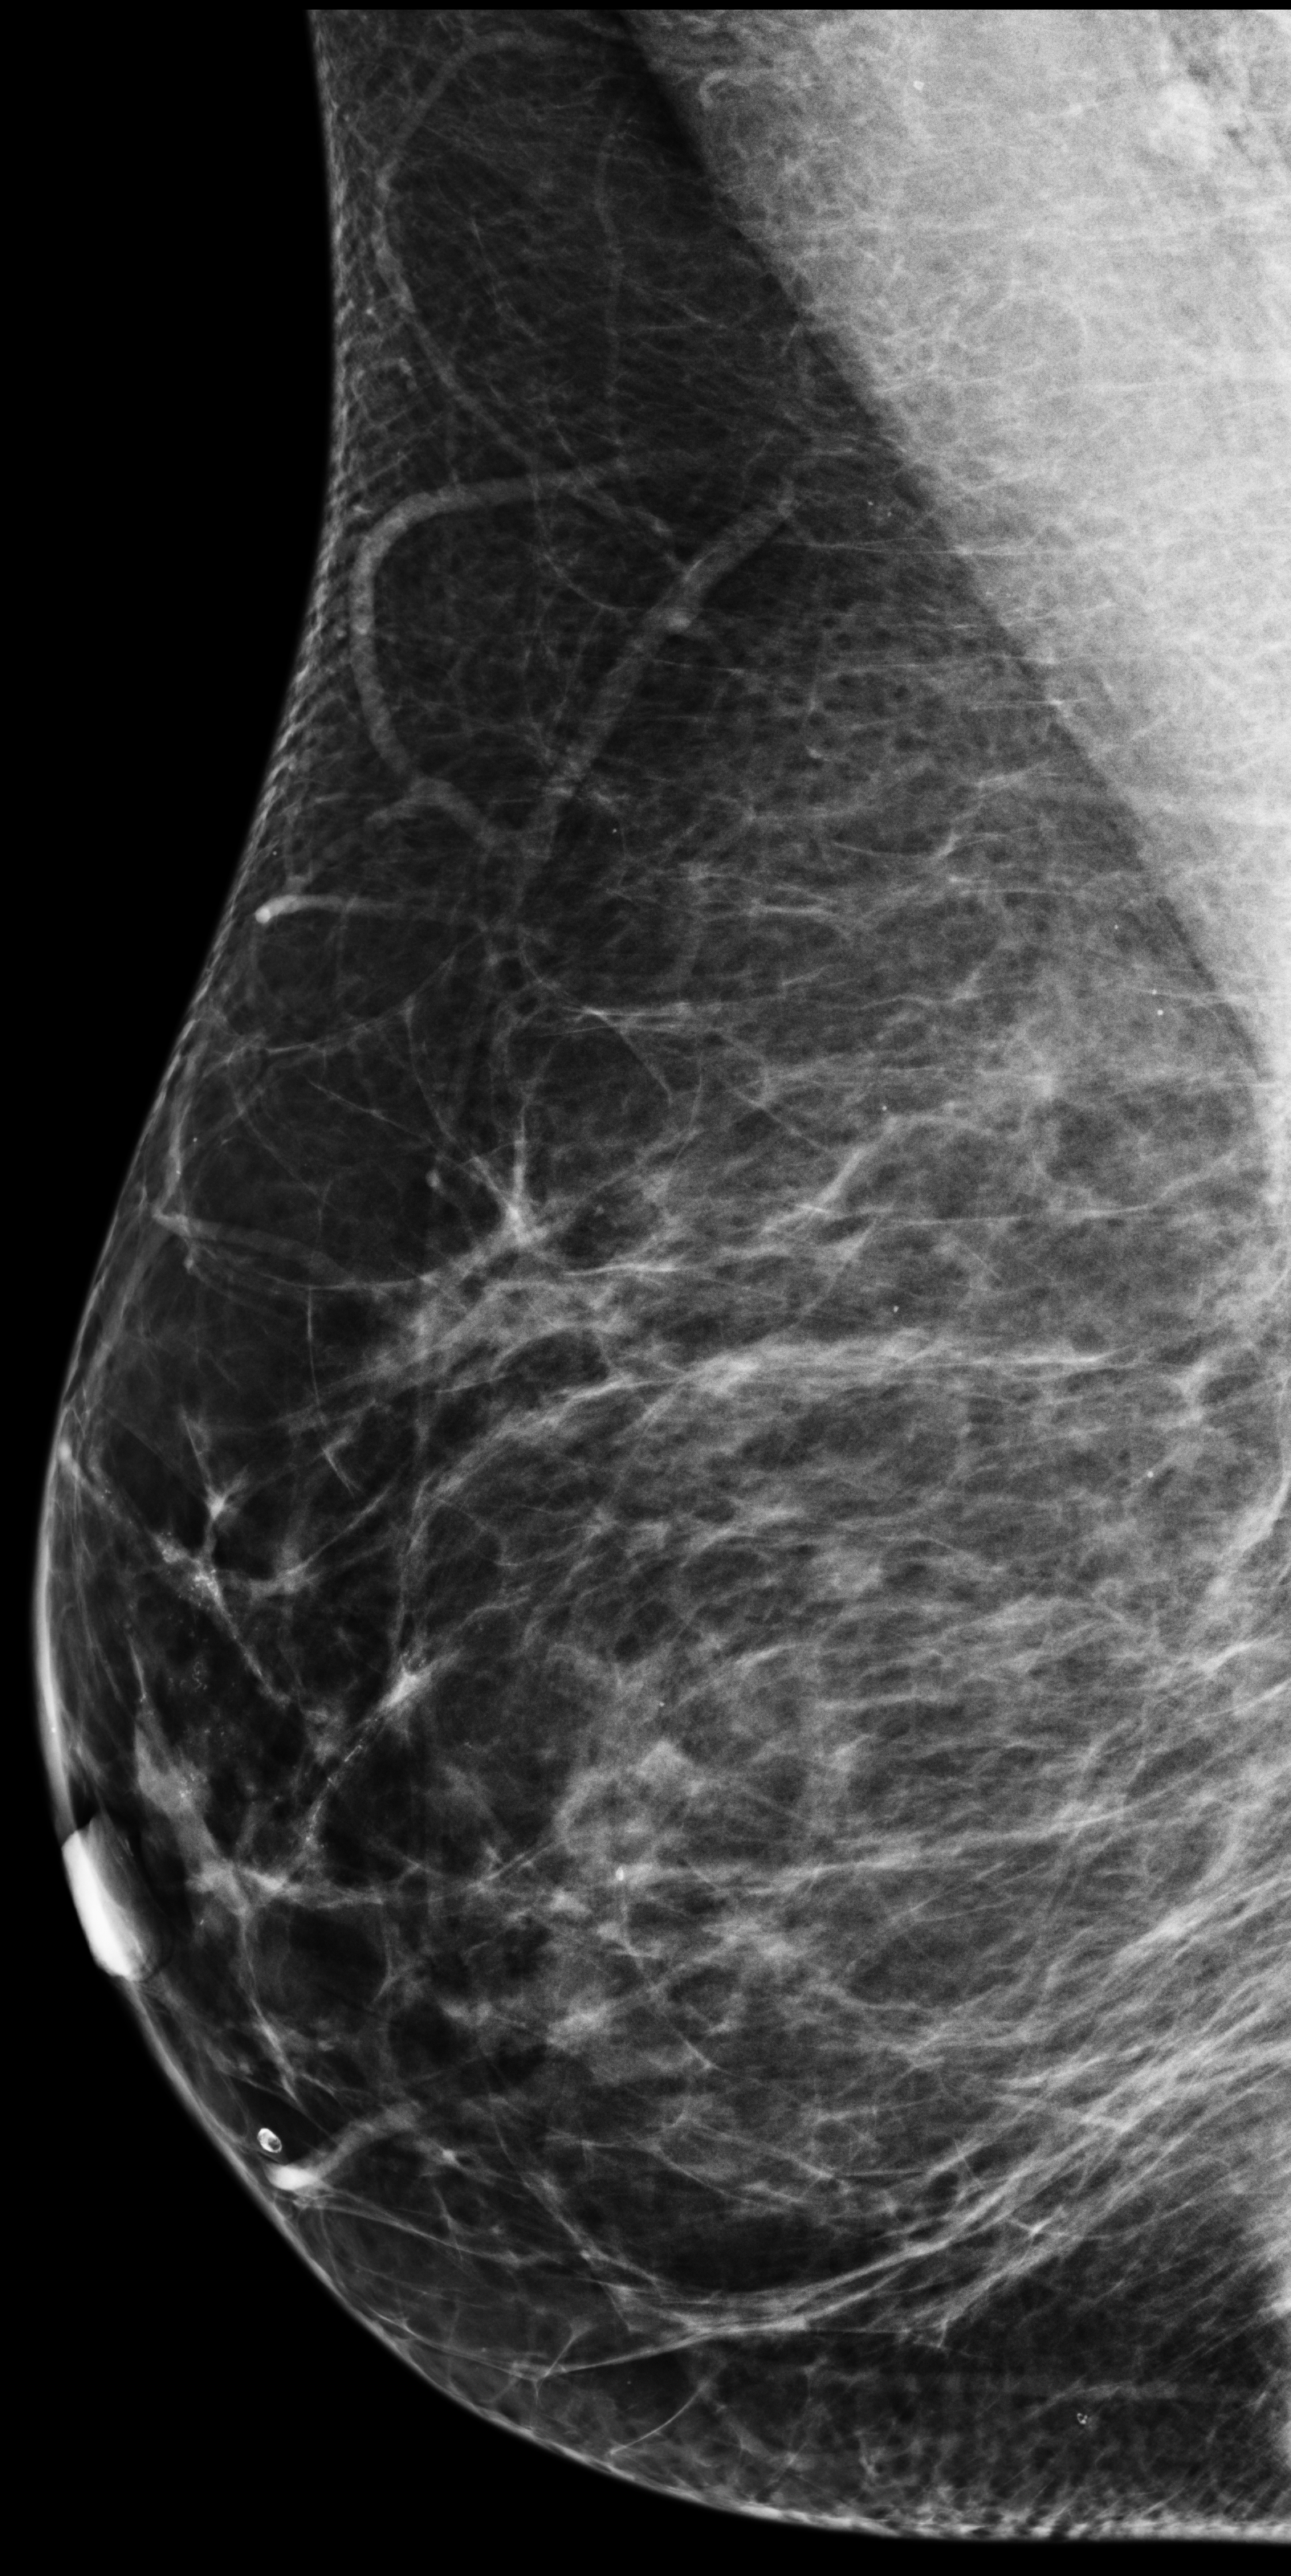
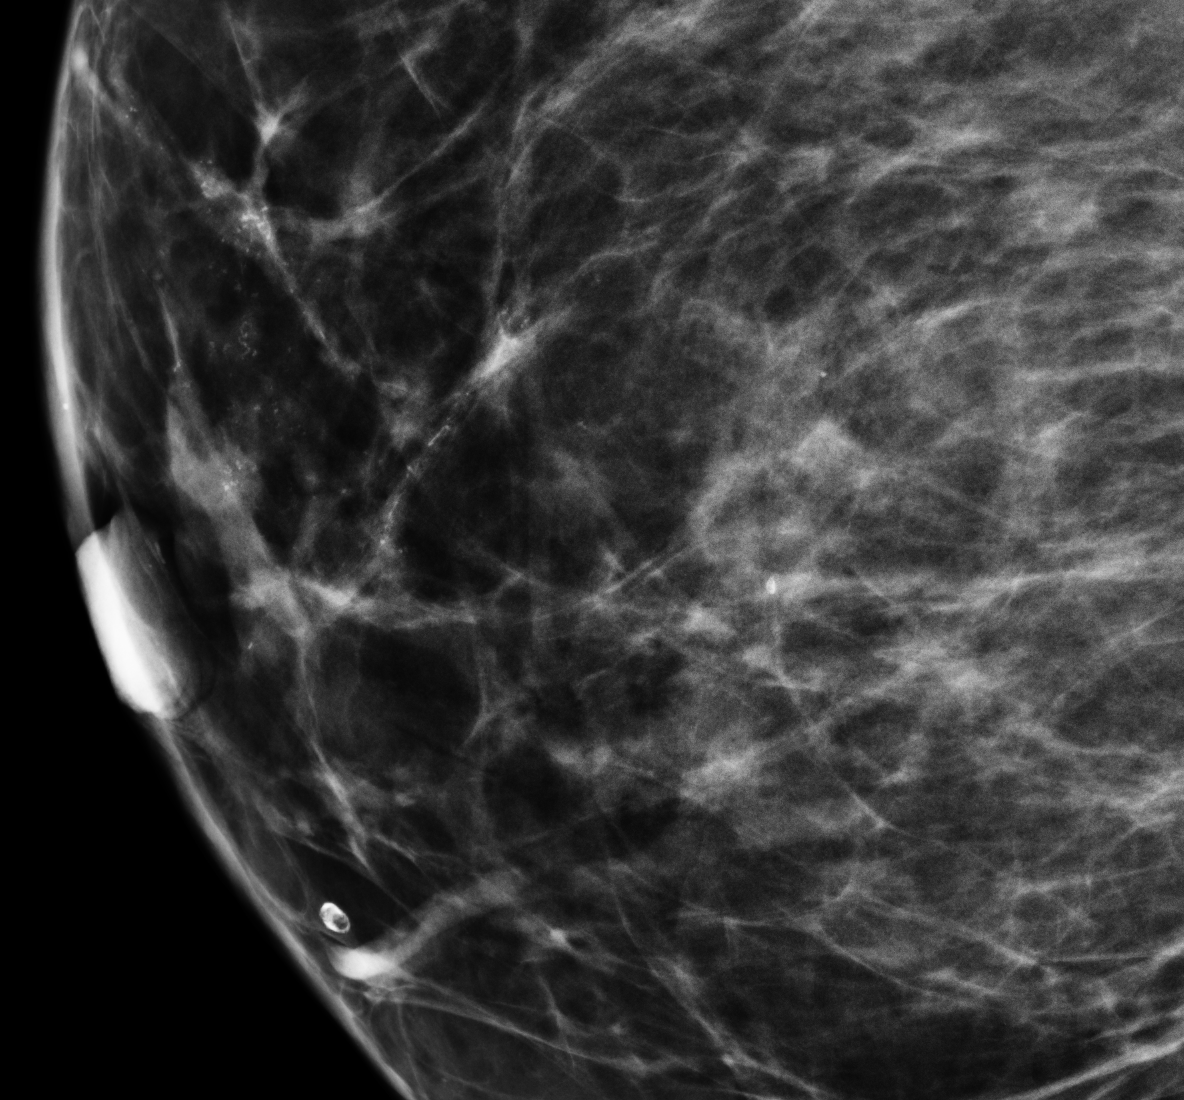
Mammogram of the right breast, mediolateral oblique (MLO) view.
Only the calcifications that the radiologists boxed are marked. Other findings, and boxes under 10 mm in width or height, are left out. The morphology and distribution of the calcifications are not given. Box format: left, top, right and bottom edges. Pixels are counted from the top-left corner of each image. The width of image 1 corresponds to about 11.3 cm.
In image 1, one box marks microcalcifications, at (left=93, top=1480, right=514, bottom=1882).
Size of the box: about 37 x 35 mm (width x height).
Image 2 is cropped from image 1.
In image 2, the box around the marked calcifications lies at (left=115, top=95, right=639, bottom=596).